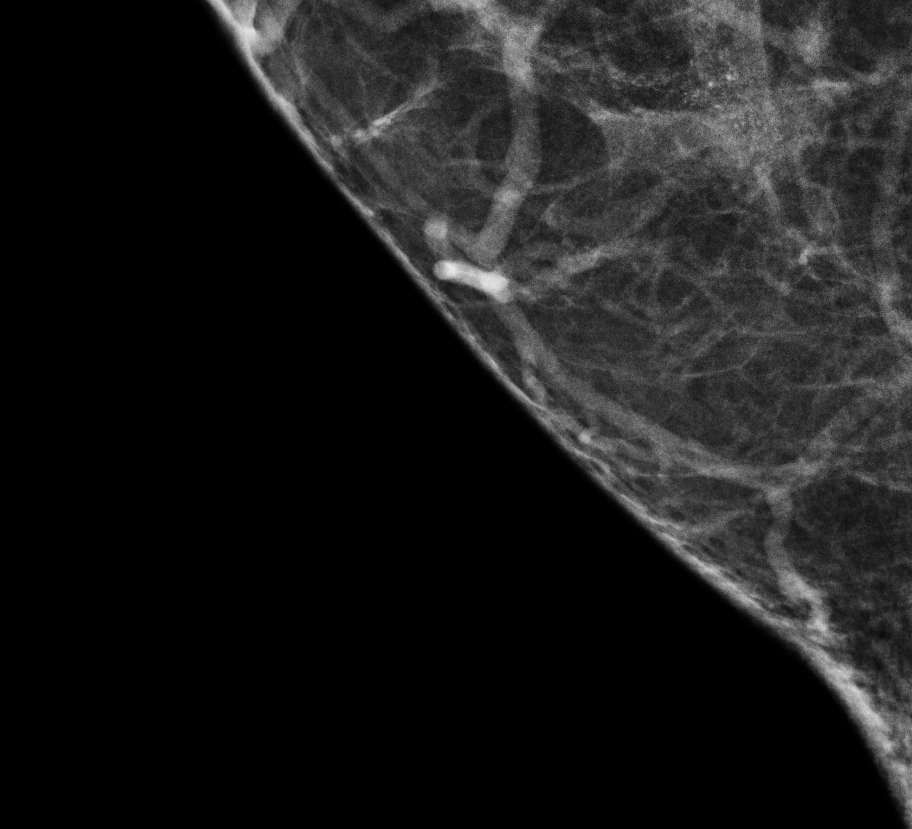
This image is cropped from a mammogram.
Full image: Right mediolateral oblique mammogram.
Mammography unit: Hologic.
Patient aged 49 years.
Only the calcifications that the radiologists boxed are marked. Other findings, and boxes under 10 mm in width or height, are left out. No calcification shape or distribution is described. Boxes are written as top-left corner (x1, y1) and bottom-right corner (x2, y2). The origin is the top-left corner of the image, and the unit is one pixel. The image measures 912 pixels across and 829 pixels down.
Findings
Microcalcifications are marked (one box): {"x1": 663, "y1": 34, "x2": 821, "y2": 204}.